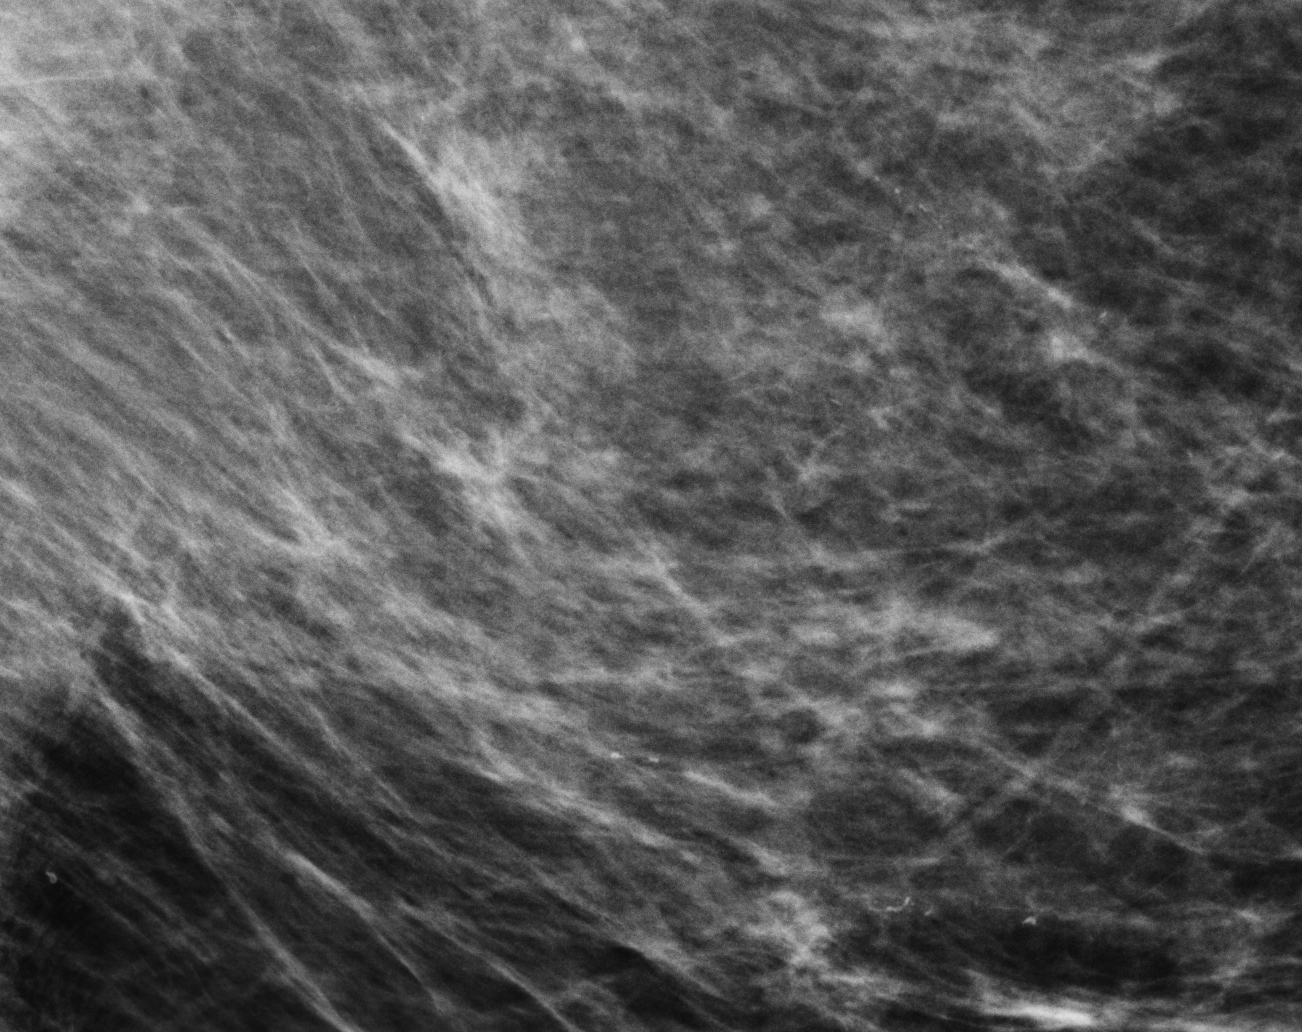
Part of a mammogram, cropped from the full view.
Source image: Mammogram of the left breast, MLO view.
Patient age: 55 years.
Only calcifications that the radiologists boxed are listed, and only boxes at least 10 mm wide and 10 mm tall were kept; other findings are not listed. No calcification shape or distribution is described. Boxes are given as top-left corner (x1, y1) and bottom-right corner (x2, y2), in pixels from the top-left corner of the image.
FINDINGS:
The radiologists marked microcalcifications: {"x1": 692, "y1": 819, "x2": 1106, "y2": 992} and {"x1": 828, "y1": 117, "x2": 1124, "y2": 324}.